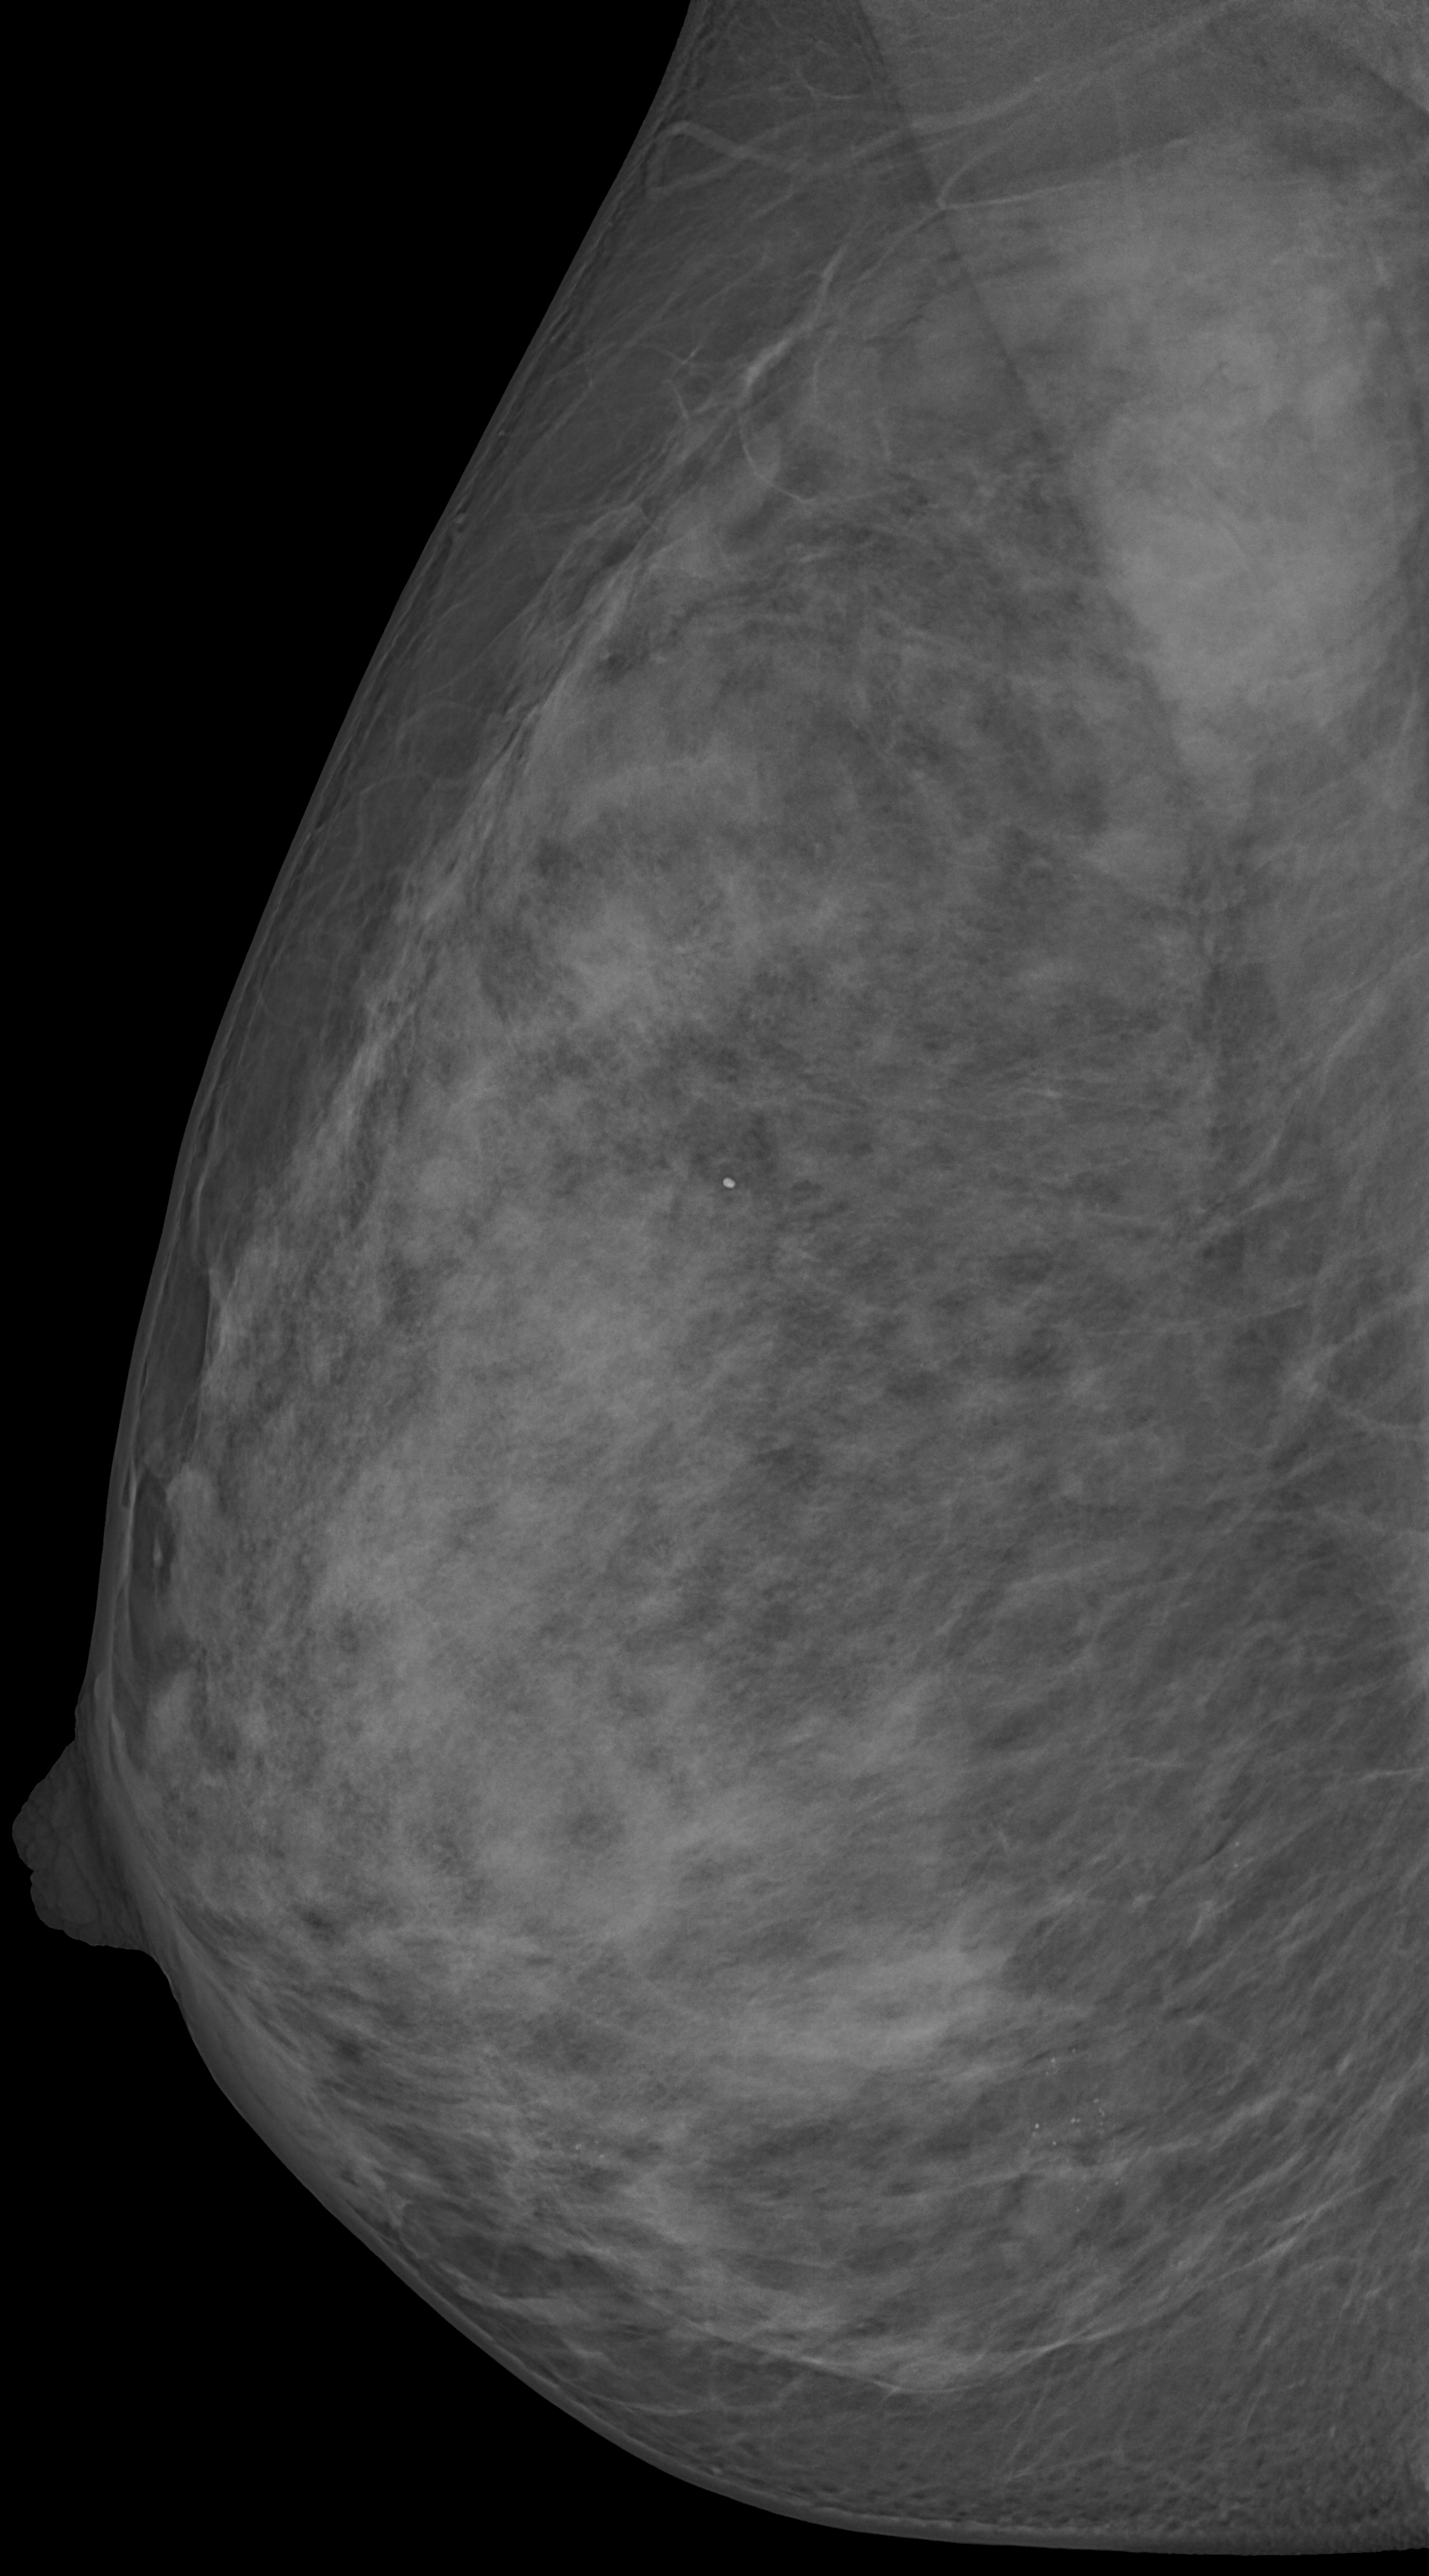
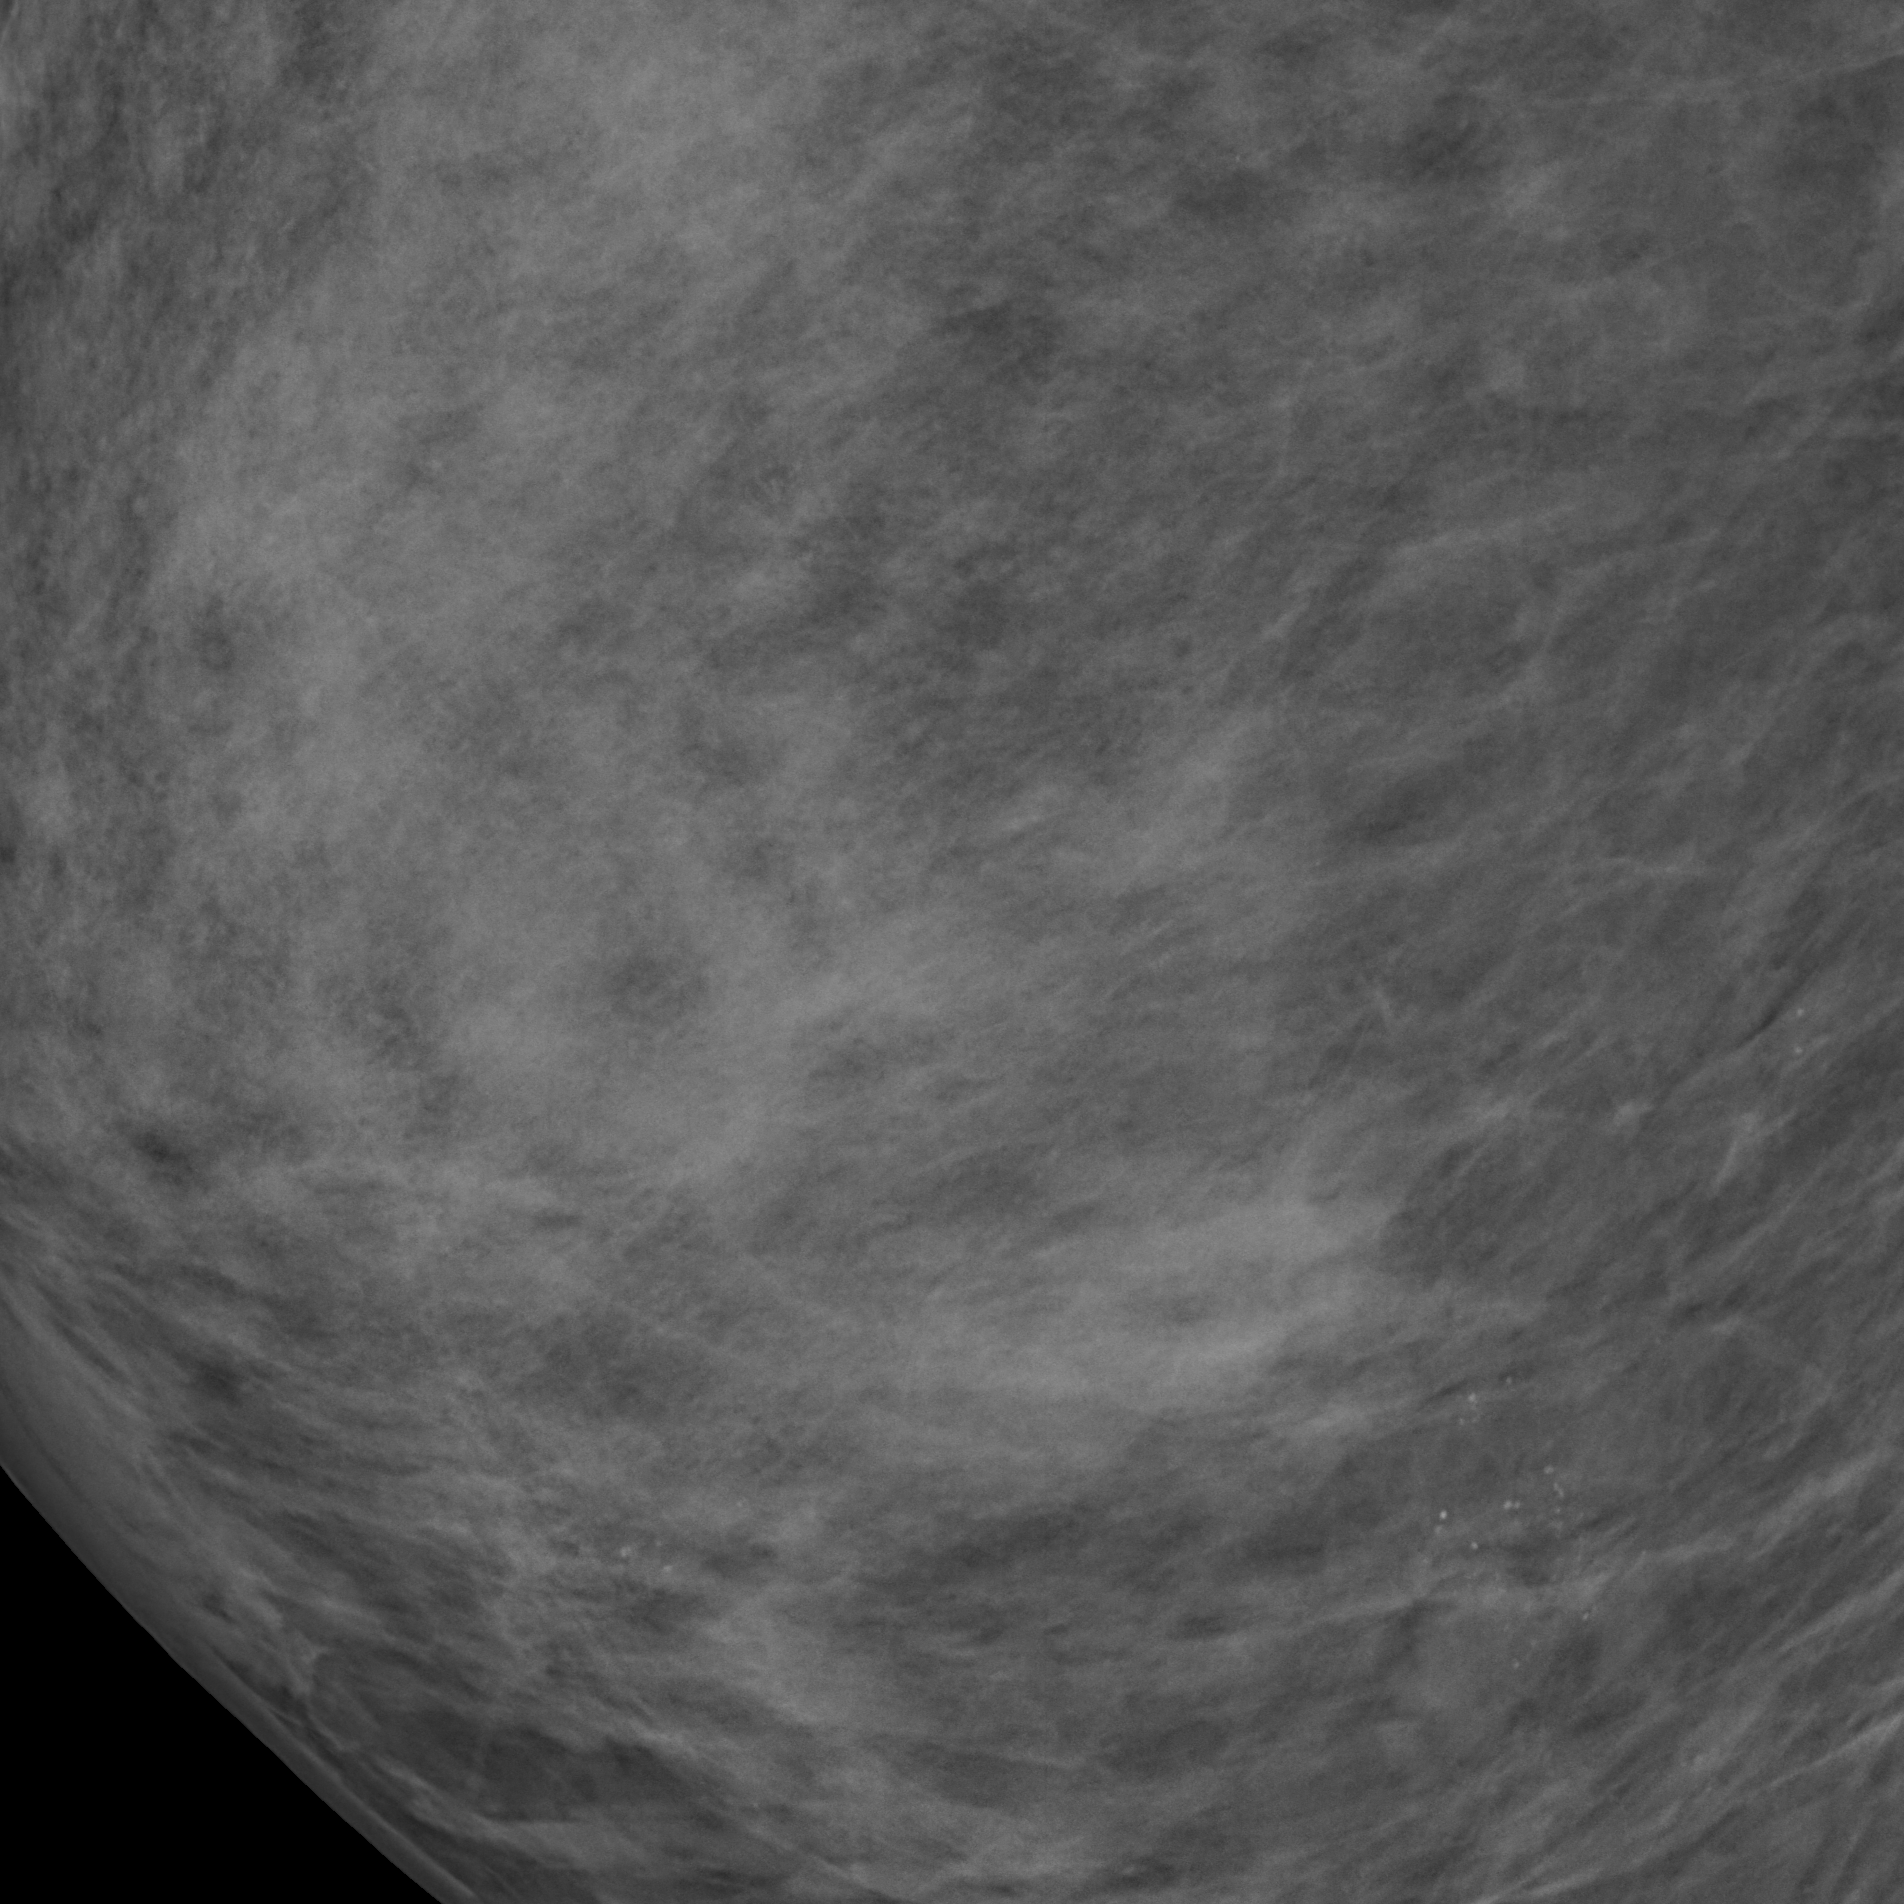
Examination: mammography. Right breast, mediolateral oblique view.
Mammography unit: Philips.
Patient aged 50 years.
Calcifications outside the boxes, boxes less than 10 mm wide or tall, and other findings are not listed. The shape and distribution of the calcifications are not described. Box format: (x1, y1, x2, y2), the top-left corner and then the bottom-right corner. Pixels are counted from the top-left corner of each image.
Marked microcalcifications in image 1: (517, 1823, 1250, 2223)
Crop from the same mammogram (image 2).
Marked microcalcifications in image 2: (517, 975, 1823, 1688)